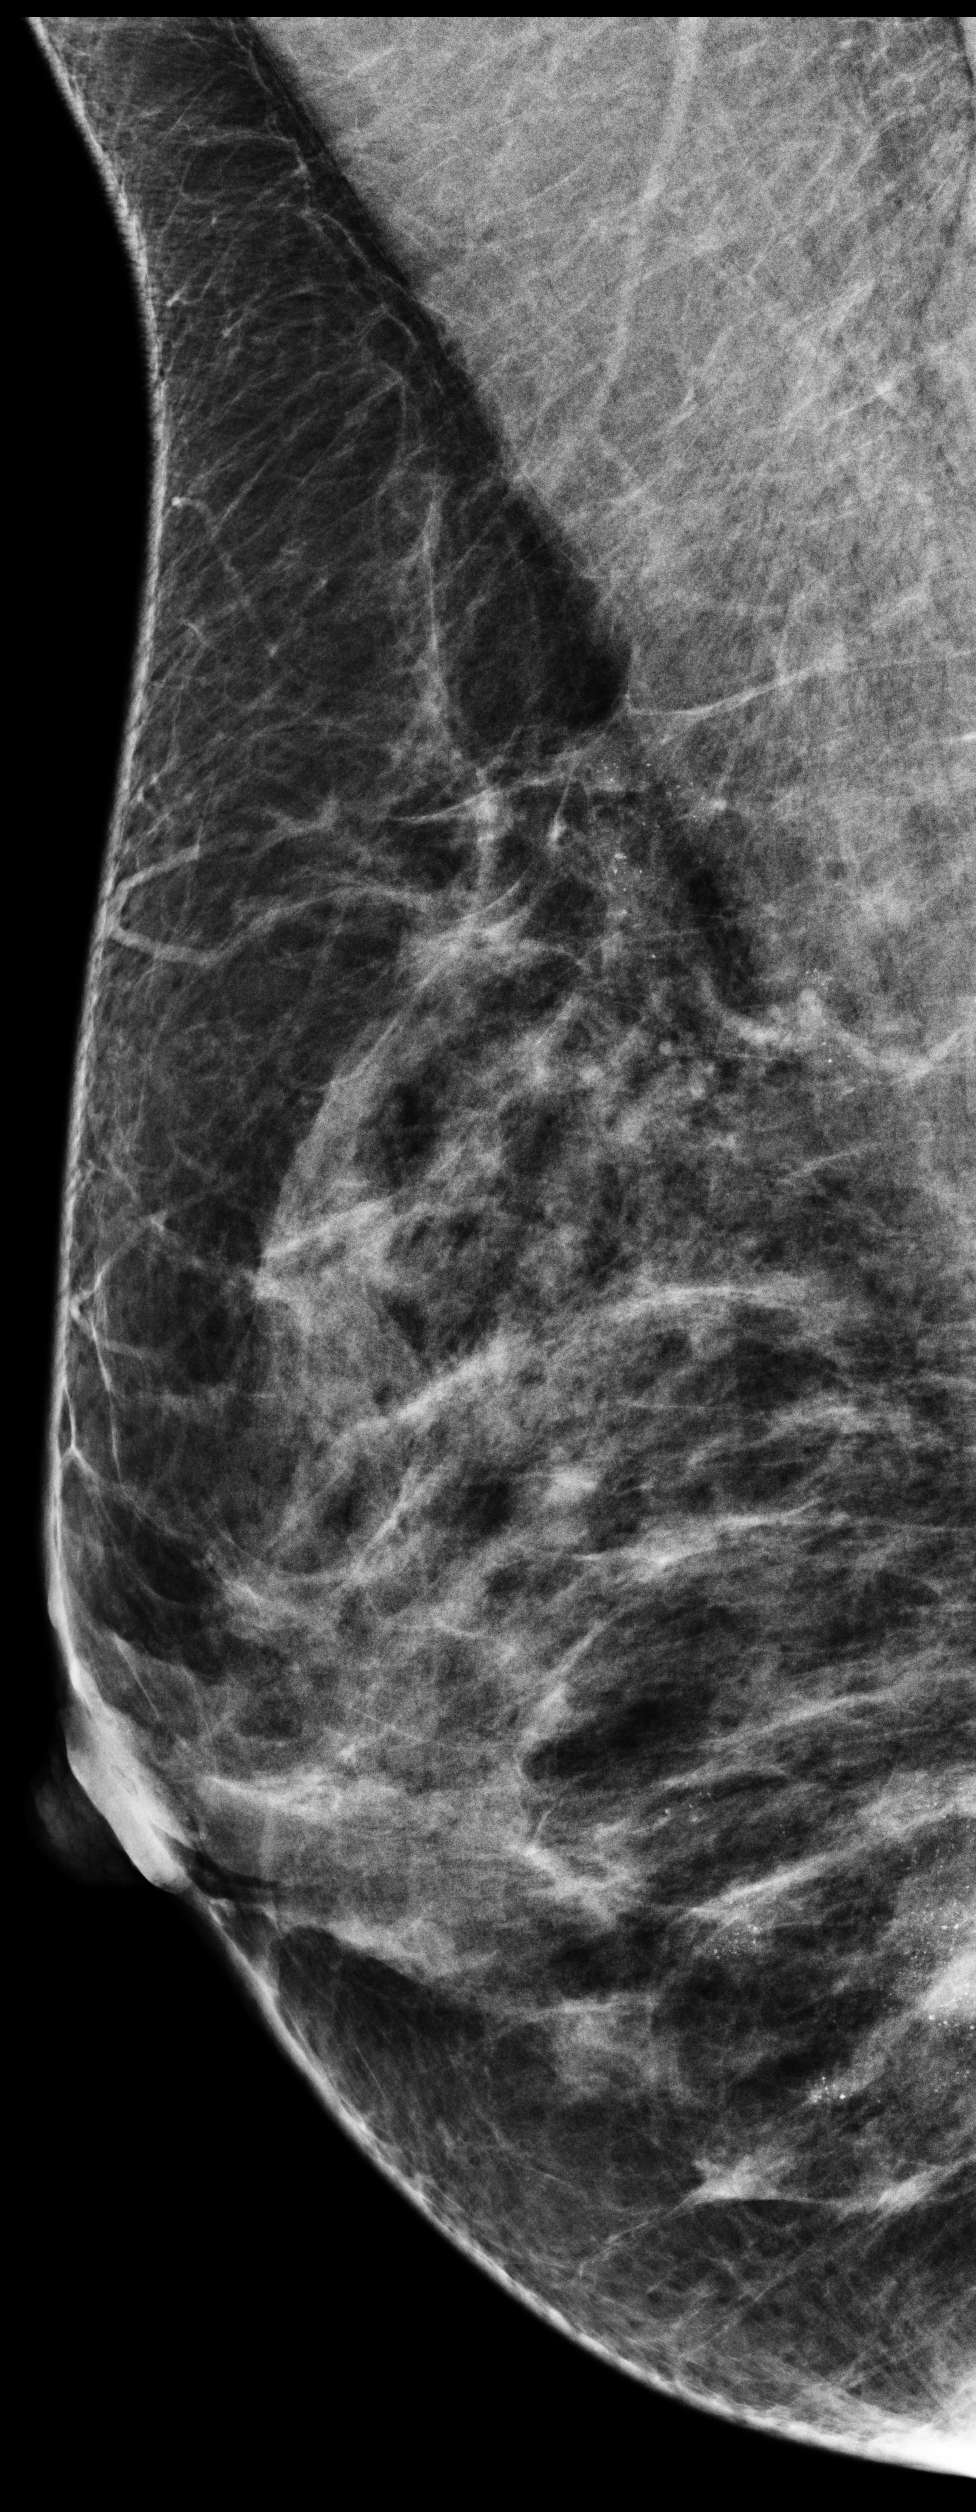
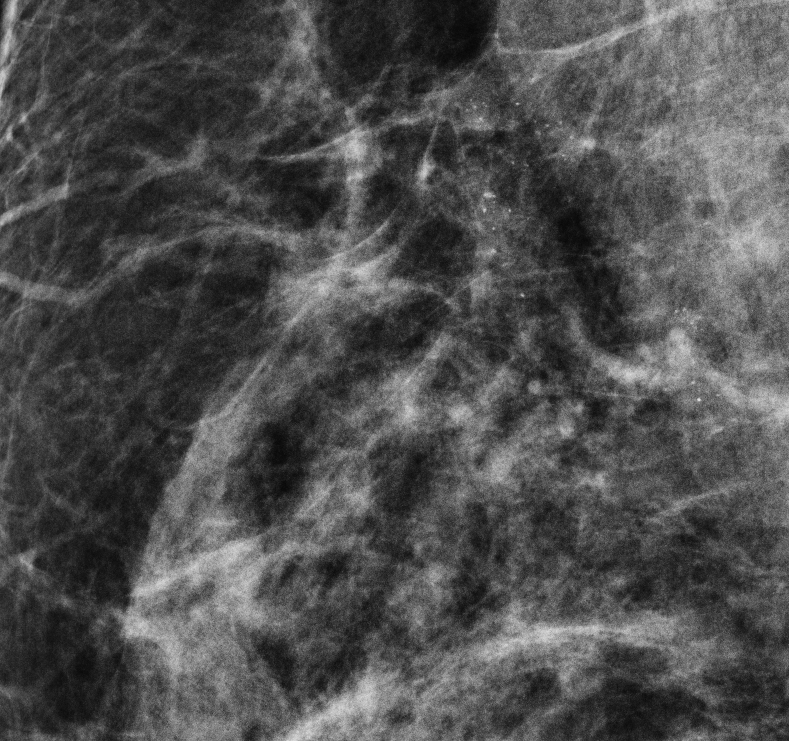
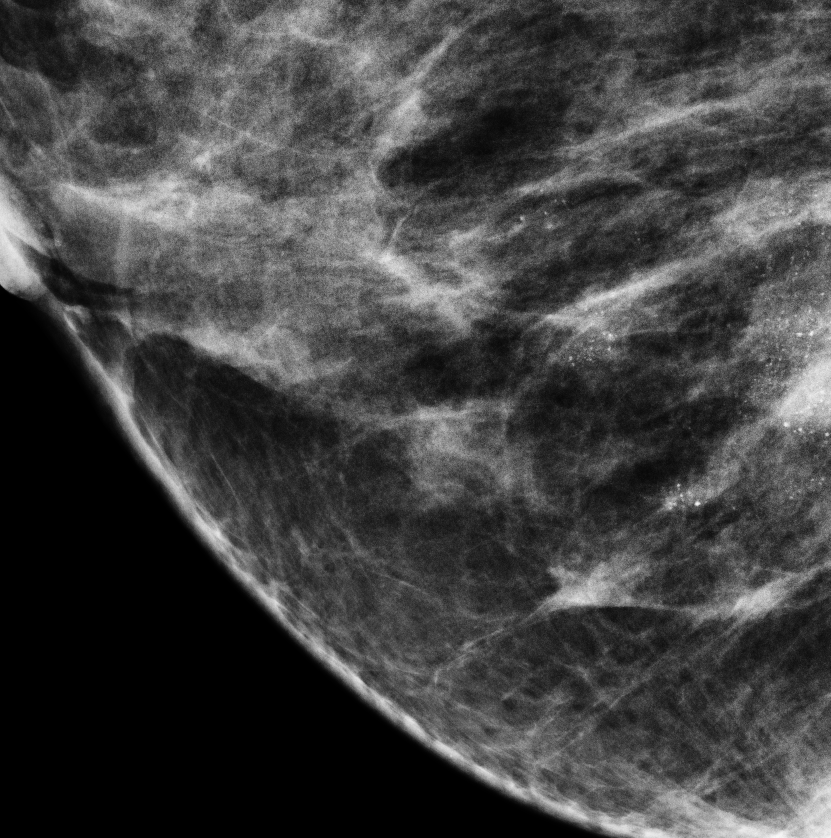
Digital mammography, right breast, MLO projection.
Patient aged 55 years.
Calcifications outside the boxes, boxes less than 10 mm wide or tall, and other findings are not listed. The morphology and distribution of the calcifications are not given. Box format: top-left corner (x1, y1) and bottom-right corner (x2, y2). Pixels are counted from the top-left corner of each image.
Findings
Microcalcifications are marked in image 1 (two boxes): (x1=552, y1=714, x2=886, y2=1078) and (x1=647, y1=1771, x2=973, y2=2169).
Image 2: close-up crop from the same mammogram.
Within this crop (image 2) the box around the marked calcifications lies at (x1=421, y1=53, x2=755, y2=417).
Image 2 contains the first of the boxes listed for image 1.
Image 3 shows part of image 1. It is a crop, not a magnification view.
In image 3, the box around the marked calcifications lies at (x1=502, y1=178, x2=828, y2=576).
Image 3 contains the second of the boxes listed for image 1.